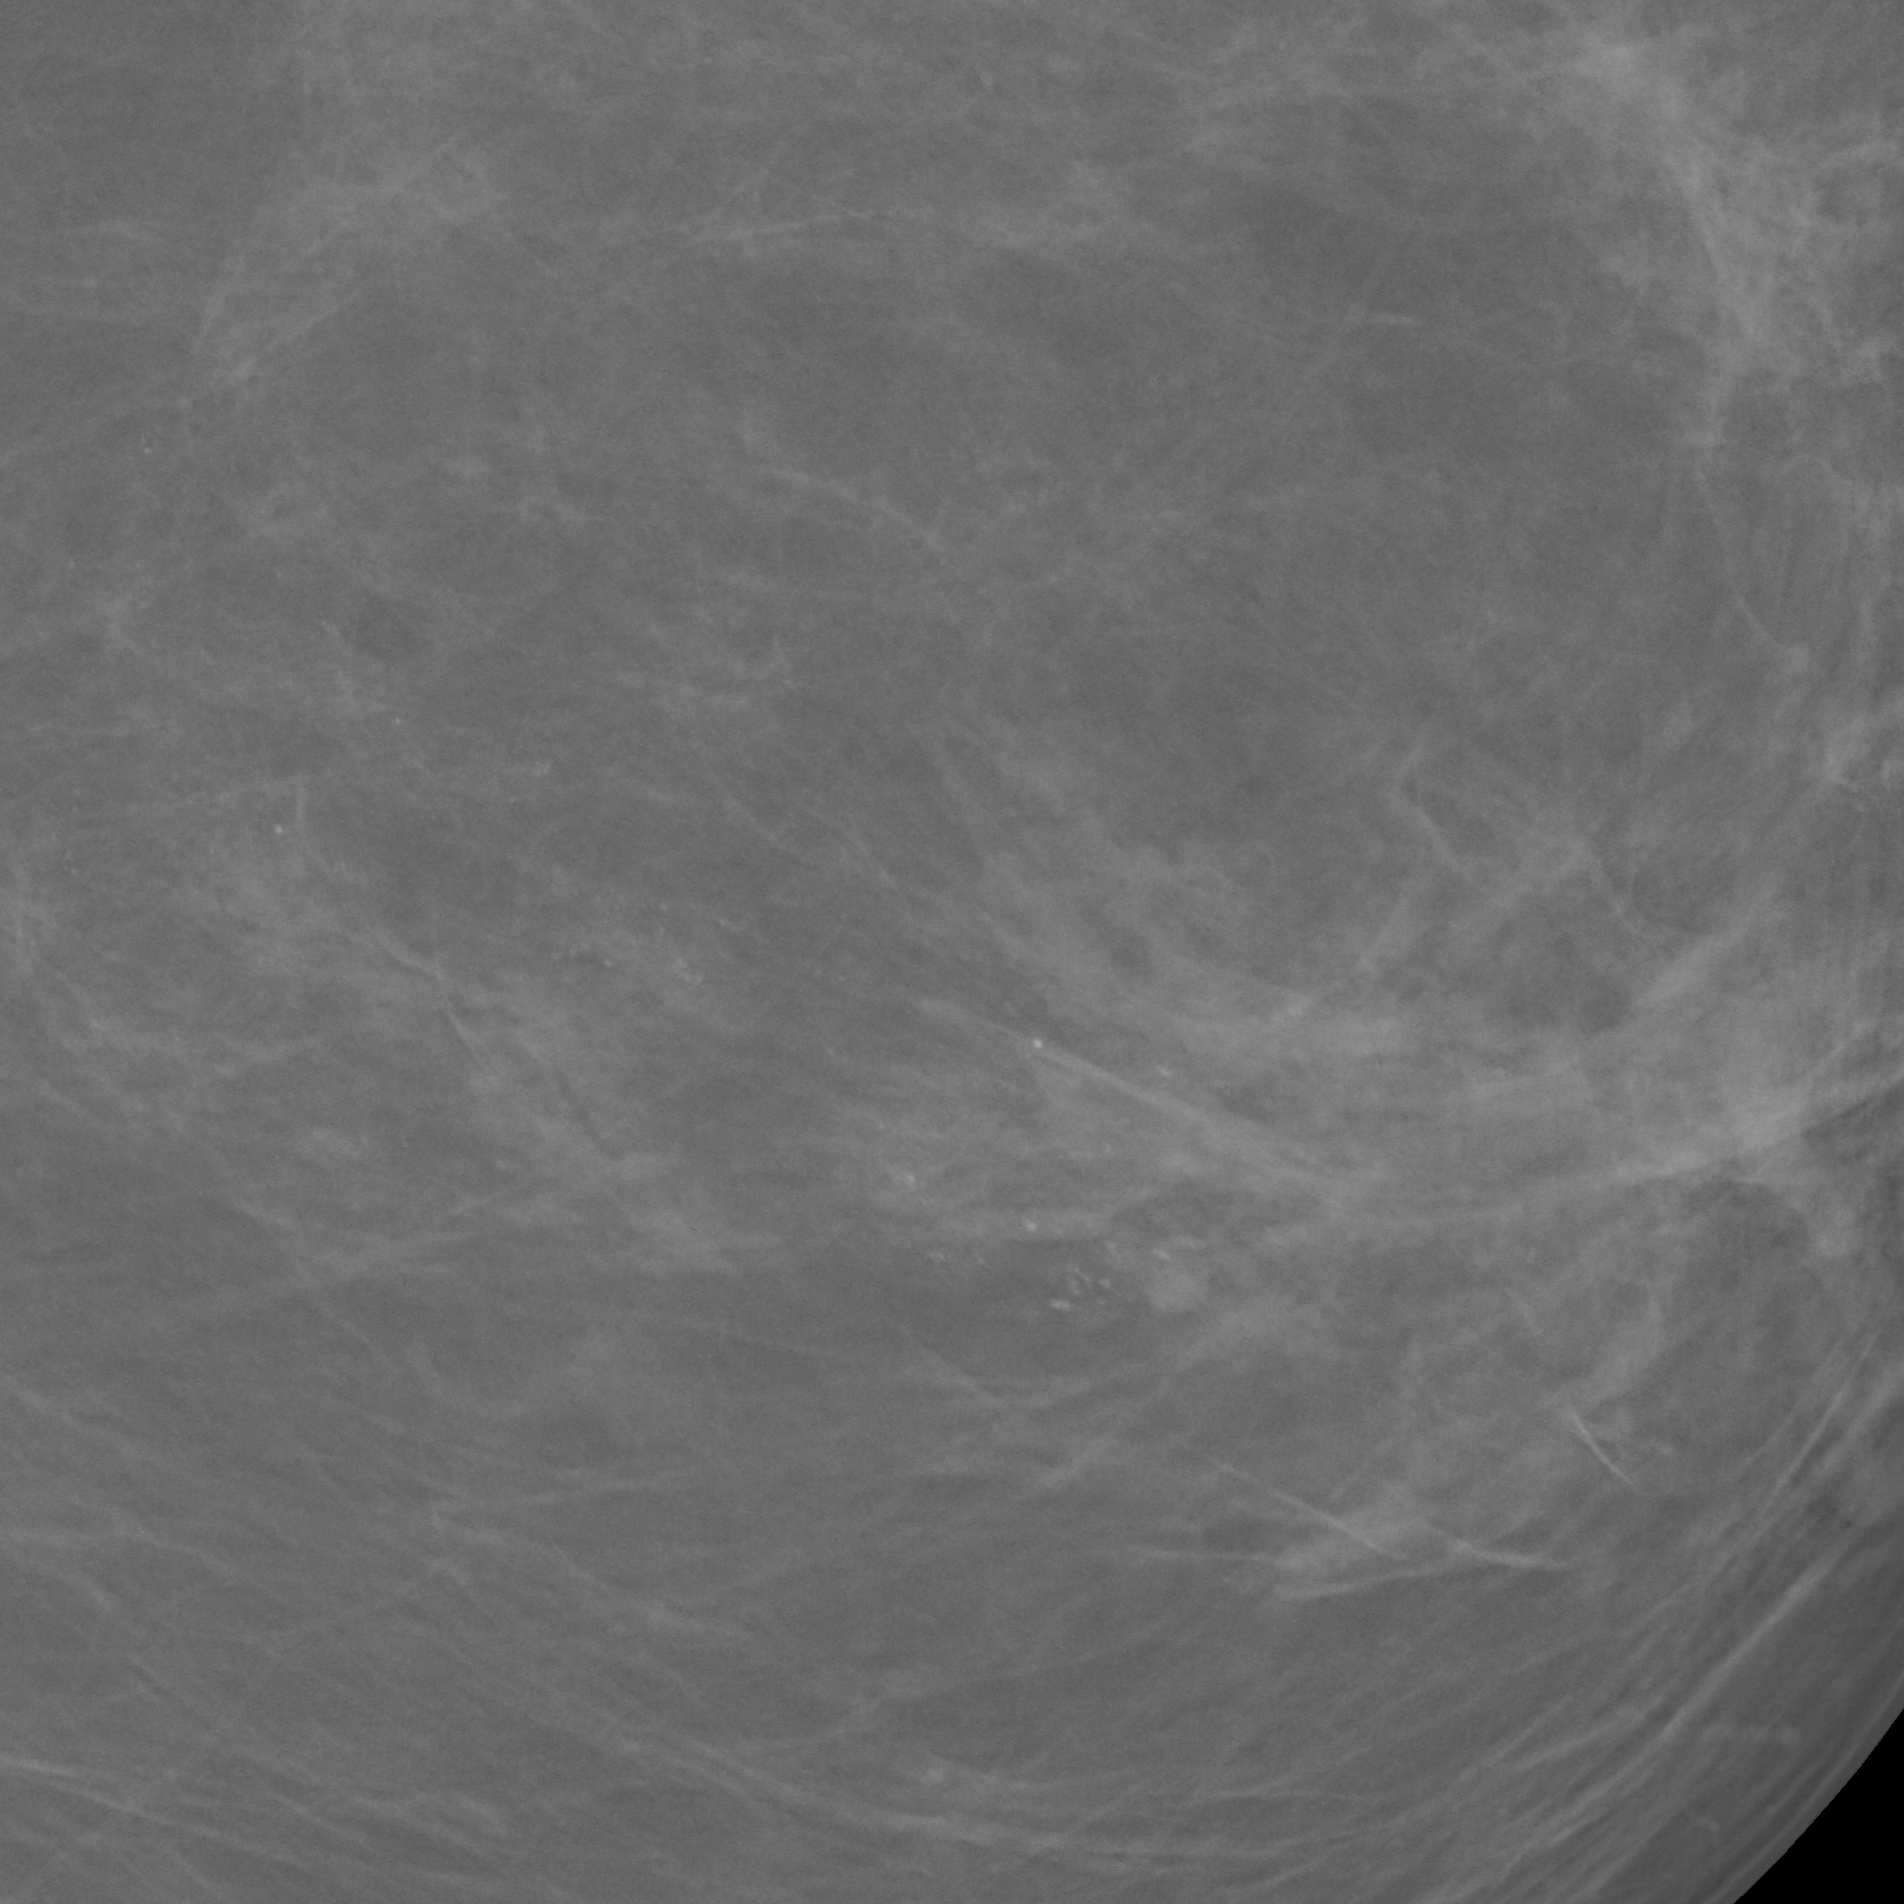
Close-up crop from a mammogram.
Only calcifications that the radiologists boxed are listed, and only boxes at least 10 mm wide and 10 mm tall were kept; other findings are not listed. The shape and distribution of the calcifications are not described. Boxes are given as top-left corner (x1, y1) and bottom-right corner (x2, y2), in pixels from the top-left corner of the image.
Calcifications are marked (one box): (x1=123, y1=495, x2=1568, y2=1378).